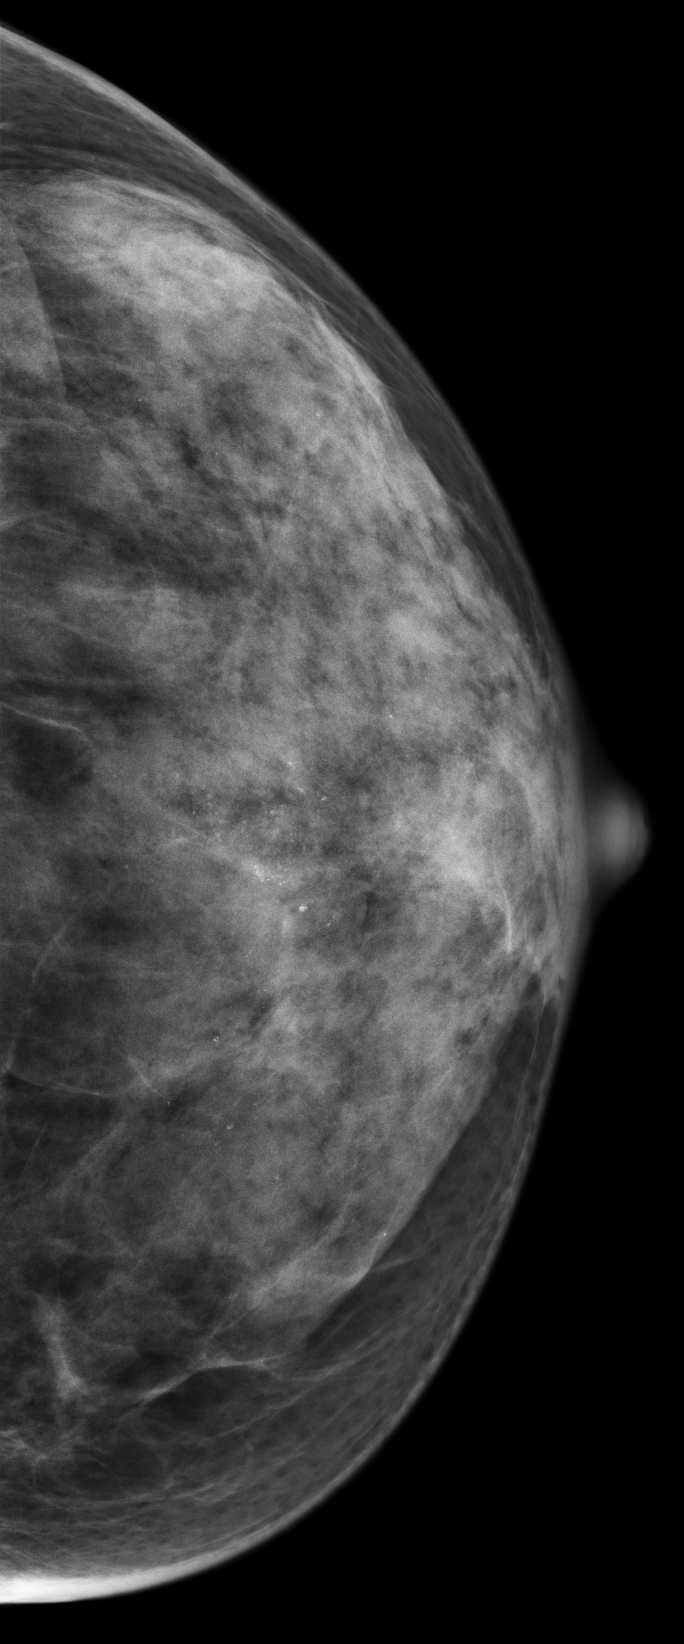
Mammogram of the left breast, craniocaudal view.
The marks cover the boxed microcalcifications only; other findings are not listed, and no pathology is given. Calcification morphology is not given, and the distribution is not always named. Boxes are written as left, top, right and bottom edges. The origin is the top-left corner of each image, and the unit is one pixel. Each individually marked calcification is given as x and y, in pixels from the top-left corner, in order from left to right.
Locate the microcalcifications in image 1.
Microcalcifications are marked in image 1 (one box): (left=68, top=672, right=412, bottom=1210).
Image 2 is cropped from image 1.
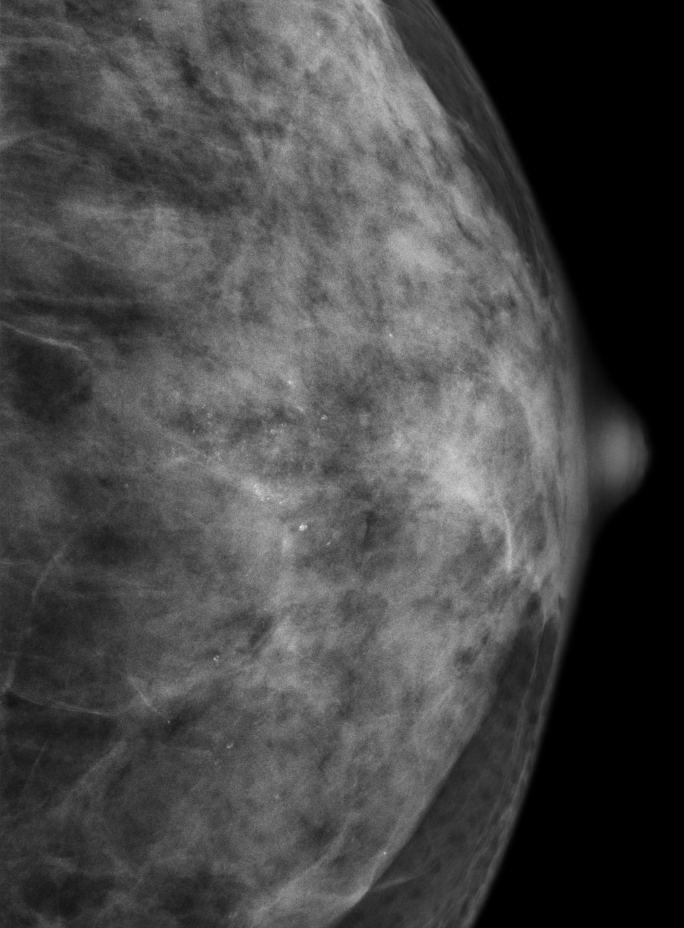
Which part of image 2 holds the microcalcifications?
The radiologists marked microcalcifications in image 2: (left=68, top=291, right=412, bottom=829).
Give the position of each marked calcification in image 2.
The radiologists marked 26 calcifications individually in image 2, at (x=126, y=485), (x=168, y=721), (x=169, y=730), (x=177, y=394), (x=193, y=431), (x=204, y=405), (x=209, y=414), (x=209, y=423), (x=215, y=659), (x=216, y=762), (x=228, y=746), (x=234, y=723), (x=244, y=441), (x=255, y=486), (x=255, y=723), (x=257, y=491), (x=268, y=498), (x=272, y=431), (x=276, y=796), (x=280, y=502), (x=290, y=382), (x=301, y=409), (x=301, y=527), (x=323, y=417), (x=328, y=543), (x=390, y=335).